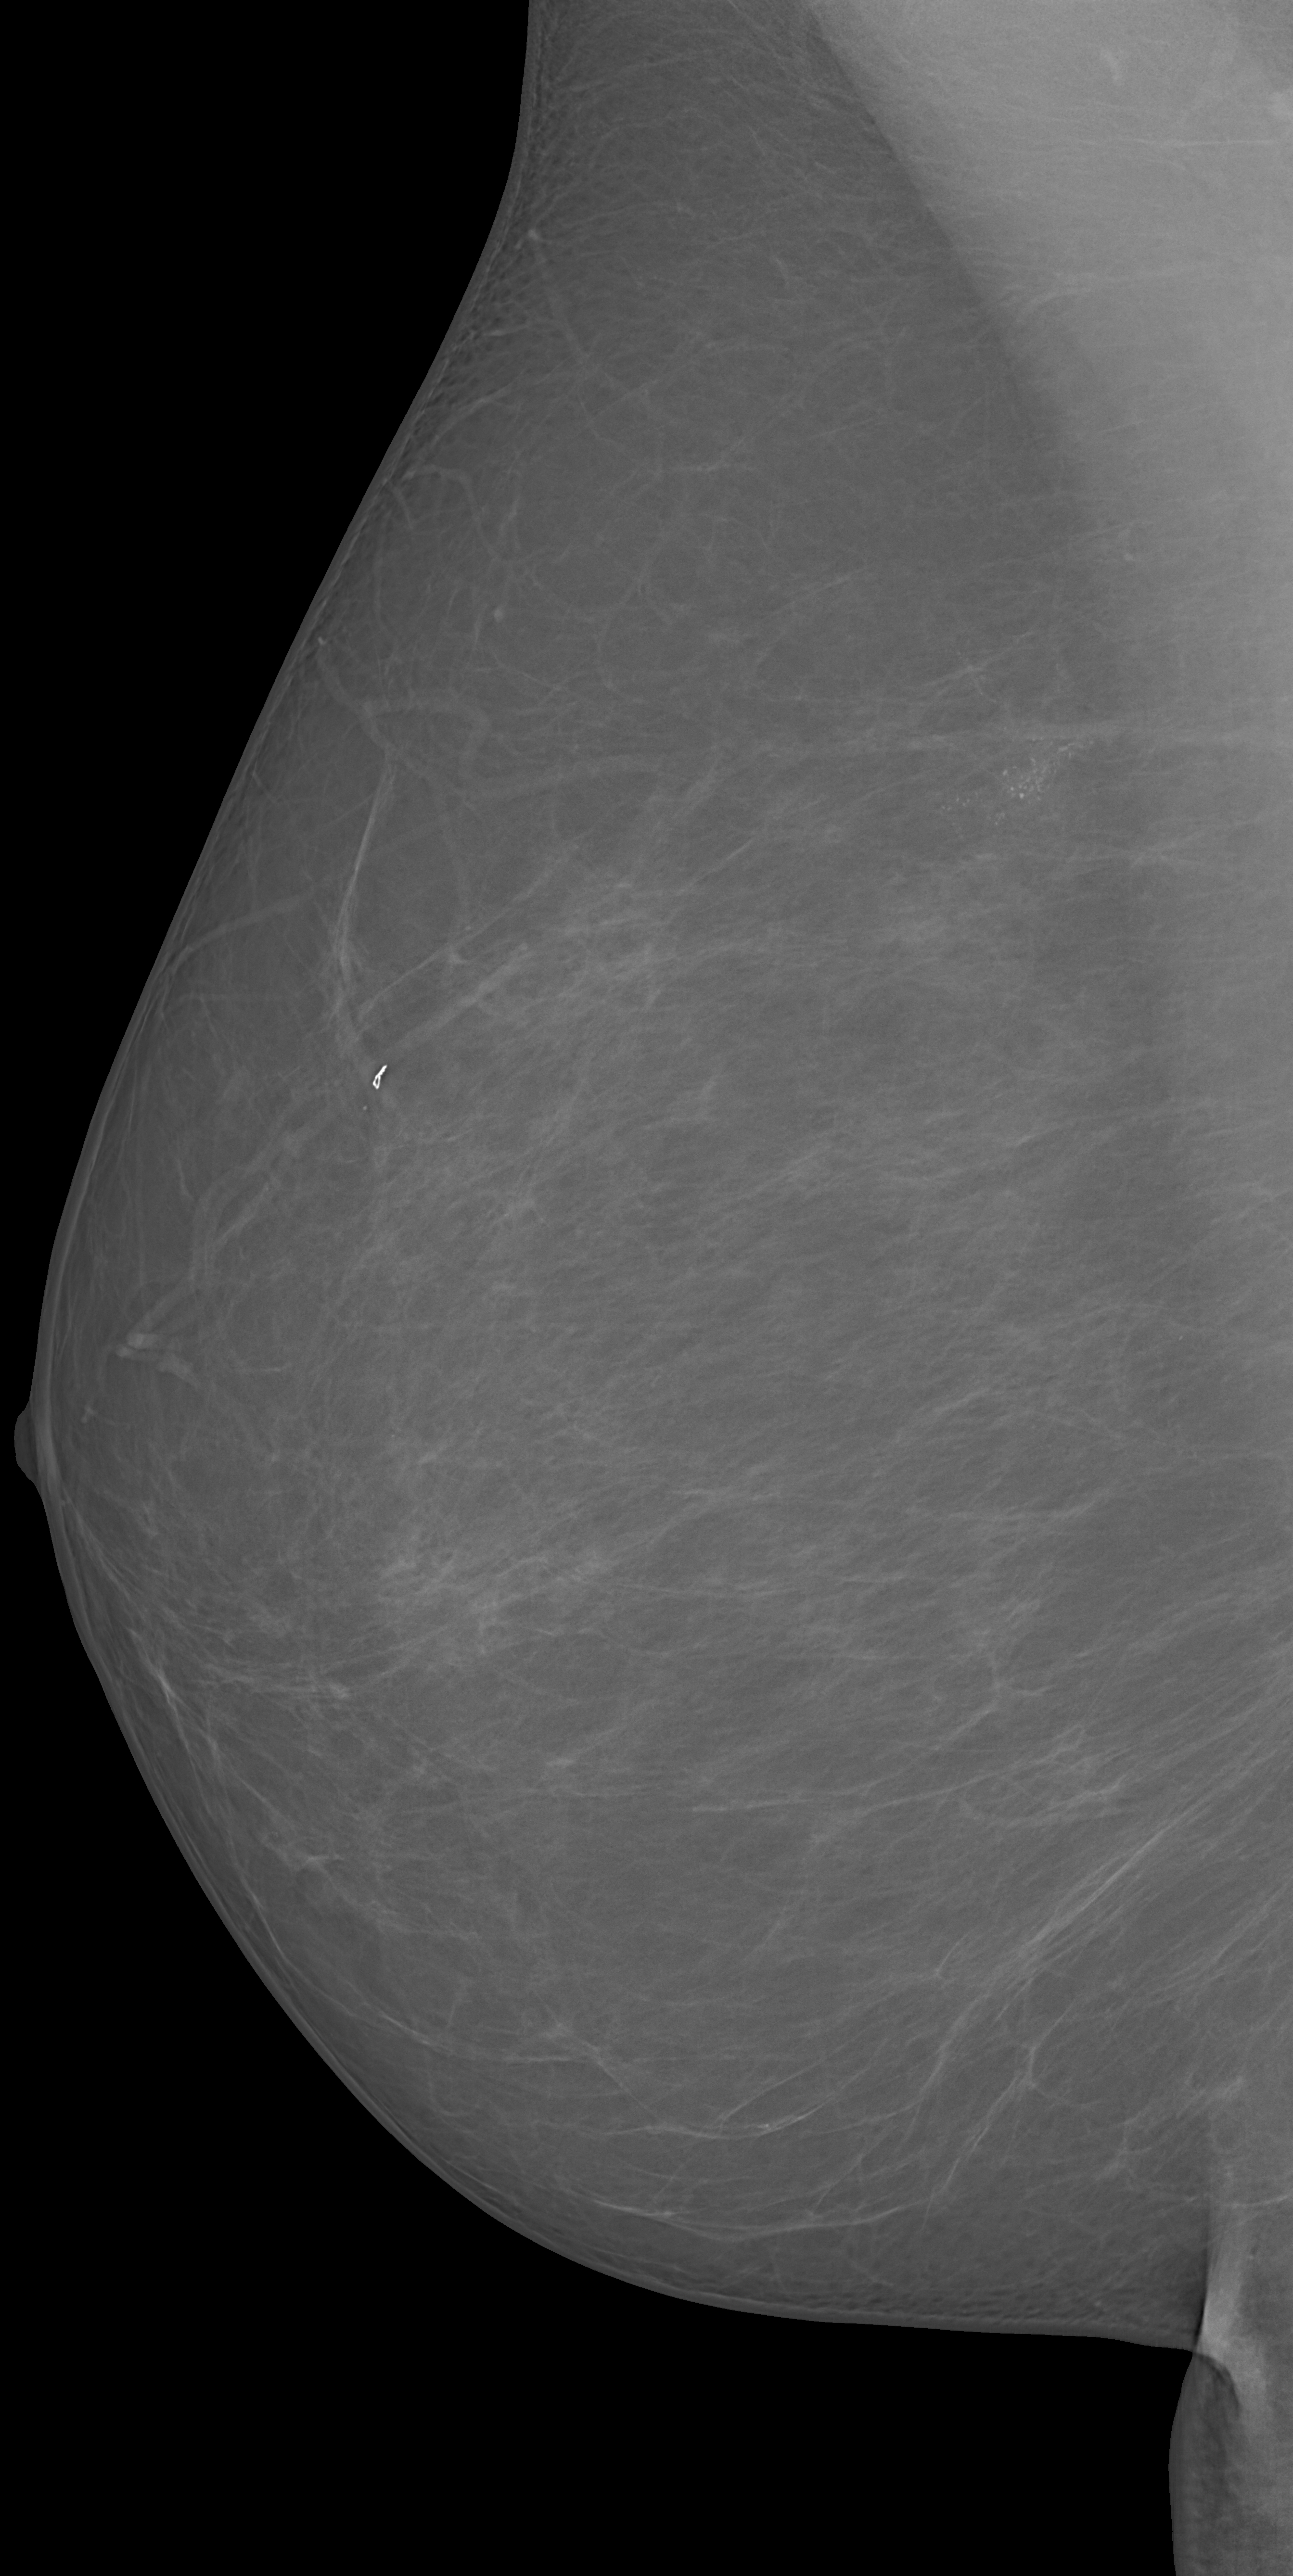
This is the mediolateral oblique view of the right breast.
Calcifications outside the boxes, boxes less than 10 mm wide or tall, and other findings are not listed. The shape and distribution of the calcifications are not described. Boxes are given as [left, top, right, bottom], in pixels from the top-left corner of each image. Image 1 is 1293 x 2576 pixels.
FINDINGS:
In image 1, one box marks calcifications, at [932, 726, 1103, 834].
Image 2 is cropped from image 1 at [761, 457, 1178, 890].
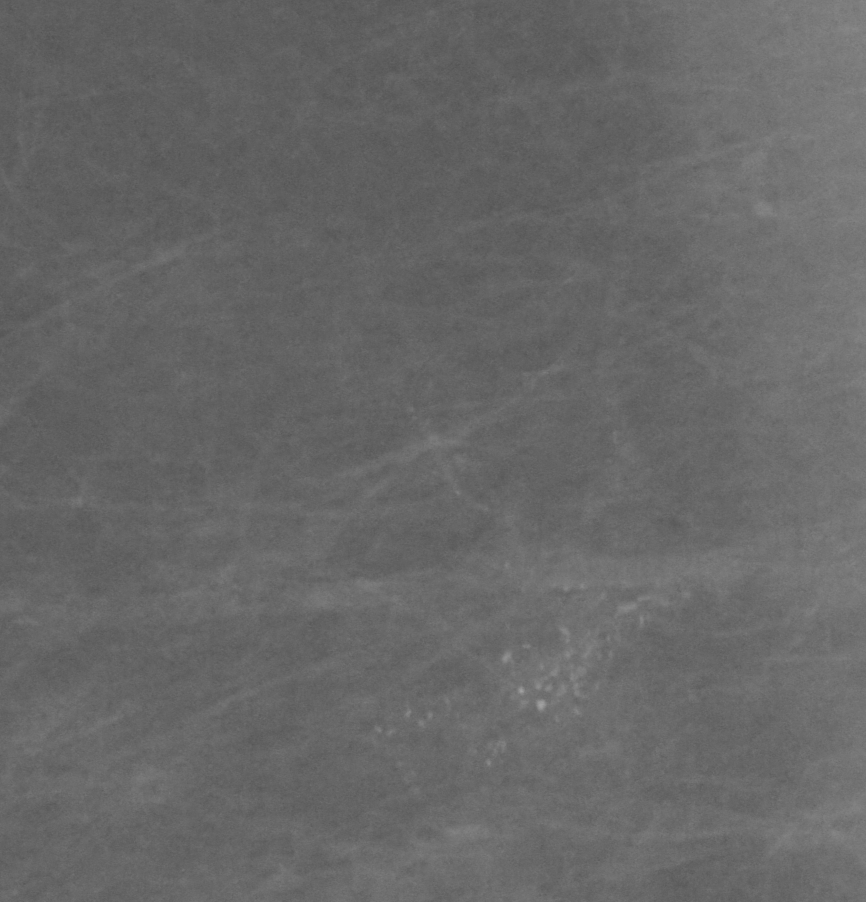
In image 2, one box marks calcifications, at [354, 561, 711, 784].